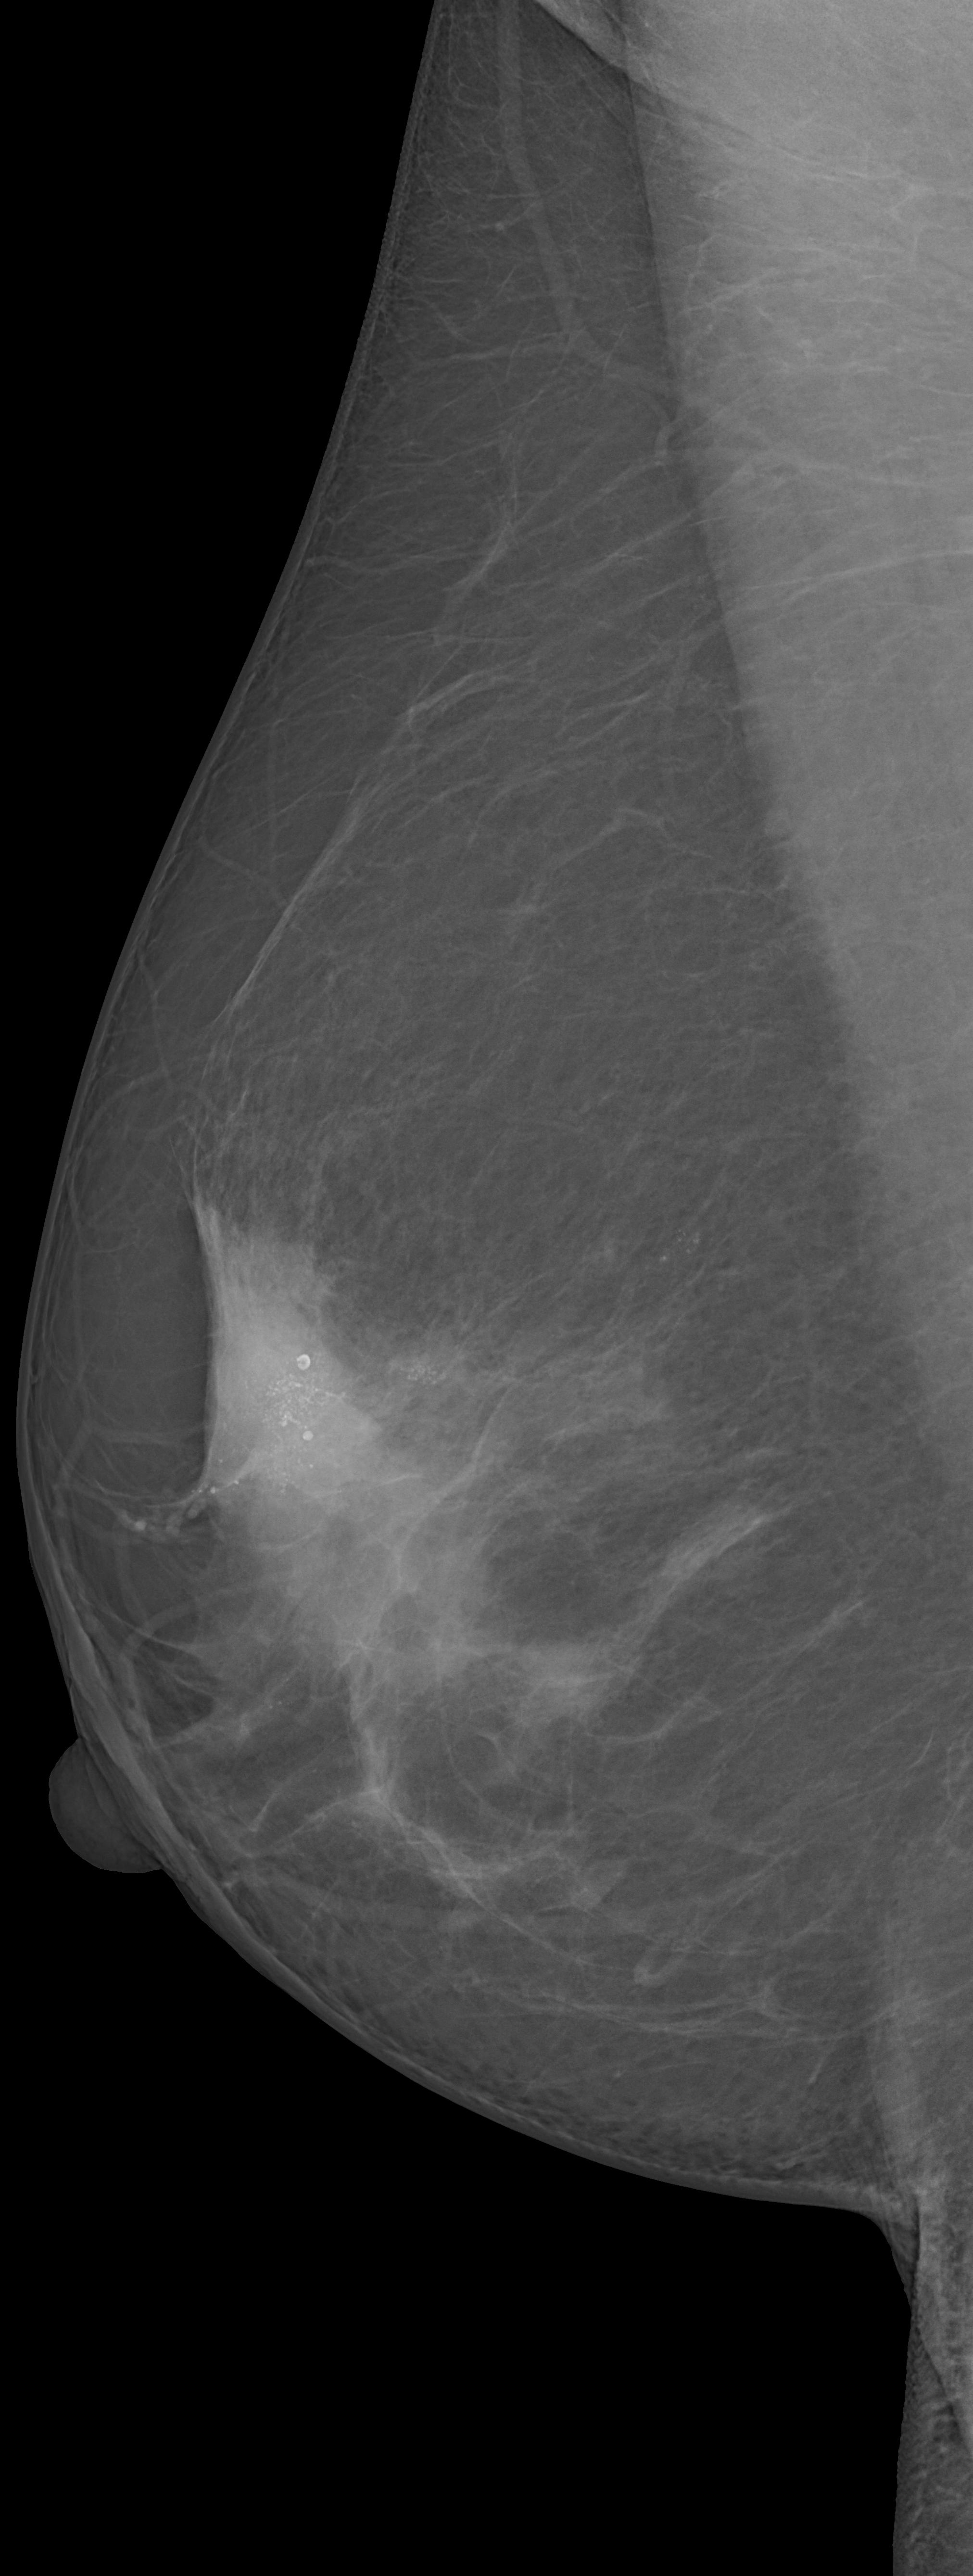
Mammogram of the right breast, mediolateral oblique (MLO) view.
Mammography unit: Philips.
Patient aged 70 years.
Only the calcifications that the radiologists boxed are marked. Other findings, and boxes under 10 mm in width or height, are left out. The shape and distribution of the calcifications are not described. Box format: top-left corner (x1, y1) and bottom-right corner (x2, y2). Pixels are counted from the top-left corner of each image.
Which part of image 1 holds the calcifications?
In image 1, one box marks calcifications, at {"x1": 173, "y1": 1355, "x2": 464, "y2": 1522}.
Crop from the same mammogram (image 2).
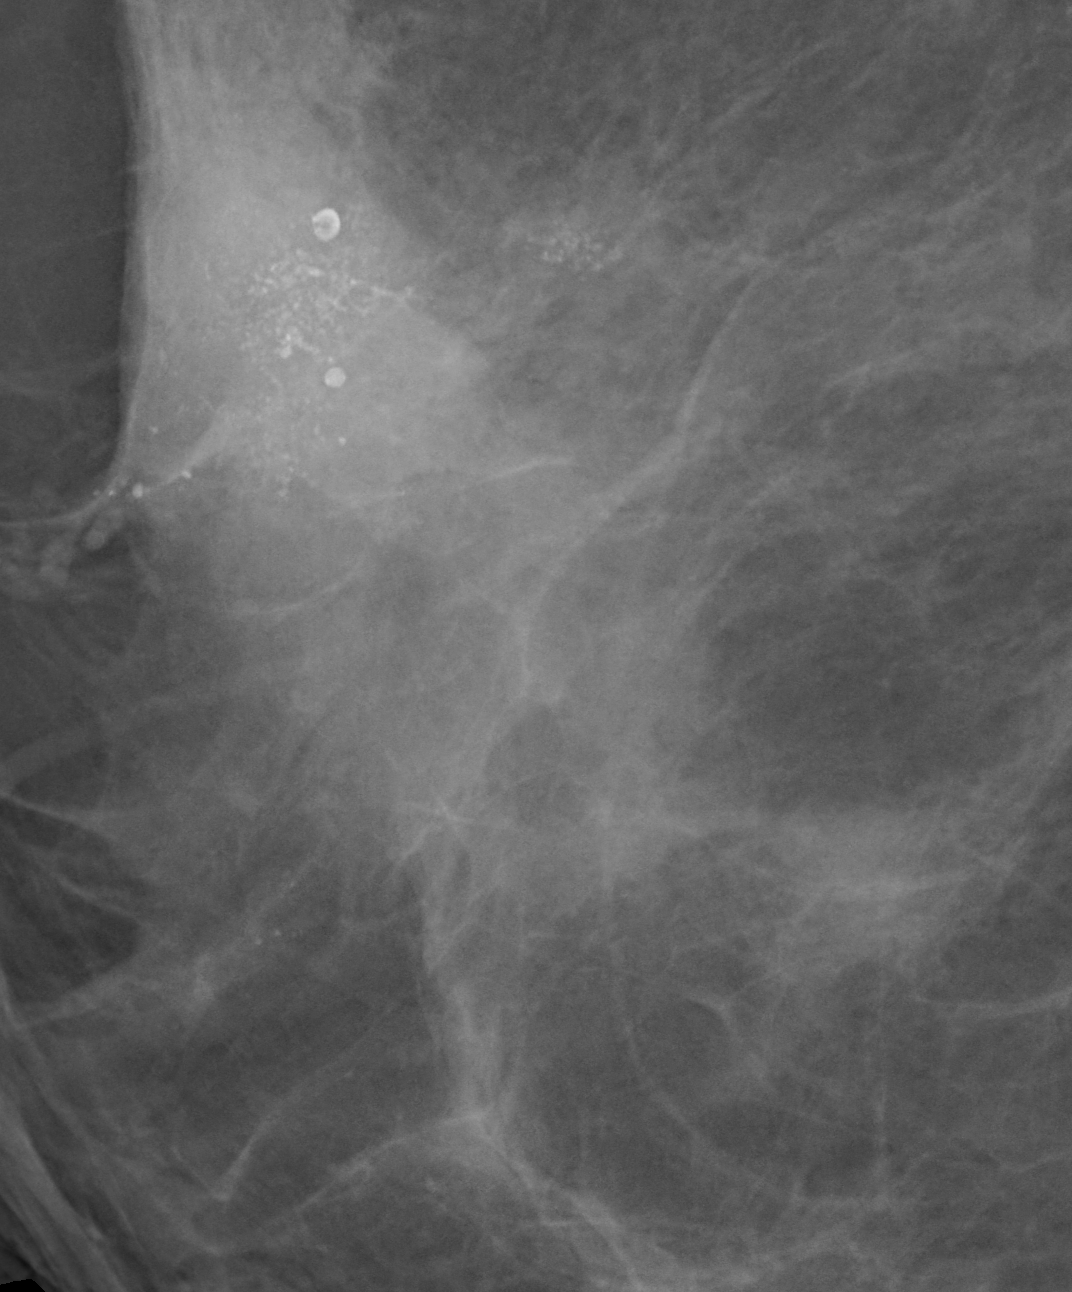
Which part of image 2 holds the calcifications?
In image 2, the box around the marked calcifications lies at {"x1": 55, "y1": 209, "x2": 660, "y2": 557}.